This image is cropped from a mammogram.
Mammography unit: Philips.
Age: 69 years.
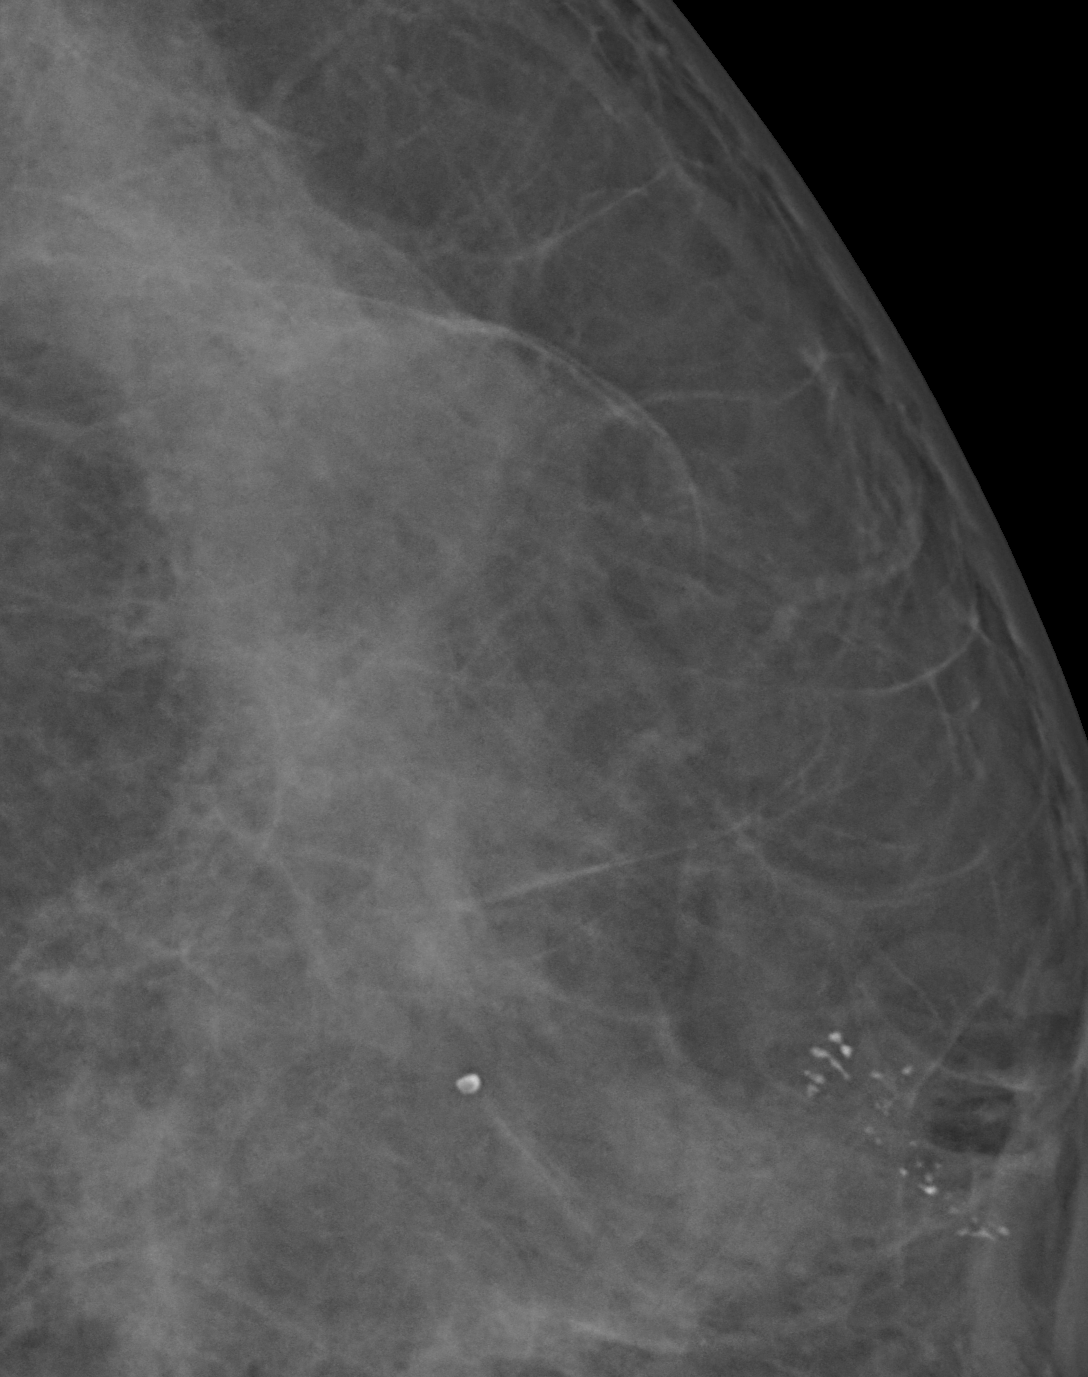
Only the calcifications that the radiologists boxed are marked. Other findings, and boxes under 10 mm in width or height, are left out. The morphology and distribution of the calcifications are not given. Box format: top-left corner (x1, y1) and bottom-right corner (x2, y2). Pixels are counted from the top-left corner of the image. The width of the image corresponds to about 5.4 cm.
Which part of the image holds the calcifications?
The radiologists marked calcifications: (x1=791, y1=1011, x2=1043, y2=1265).
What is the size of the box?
Size of the box: about 13 x 13 mm (width x height).